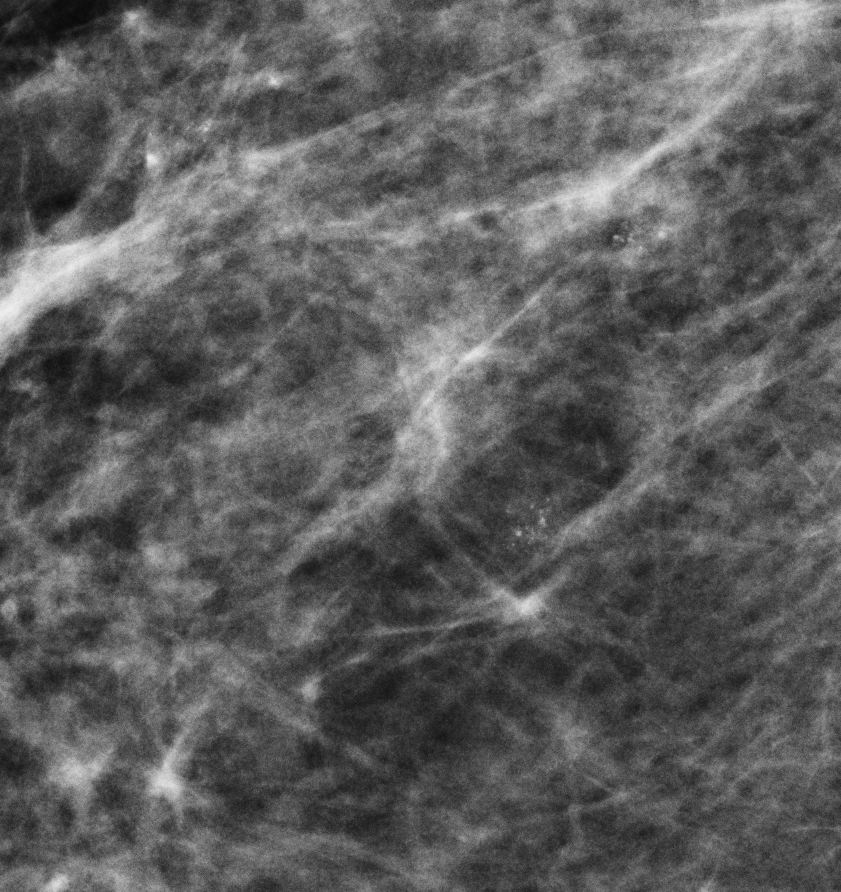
This image is cropped from a mammogram.
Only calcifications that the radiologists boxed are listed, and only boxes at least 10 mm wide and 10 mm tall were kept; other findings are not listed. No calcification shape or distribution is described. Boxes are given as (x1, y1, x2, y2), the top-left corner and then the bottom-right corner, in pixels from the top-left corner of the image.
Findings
Microcalcifications are marked (two boxes): (56, 28, 299, 270) and (491, 177, 720, 393).